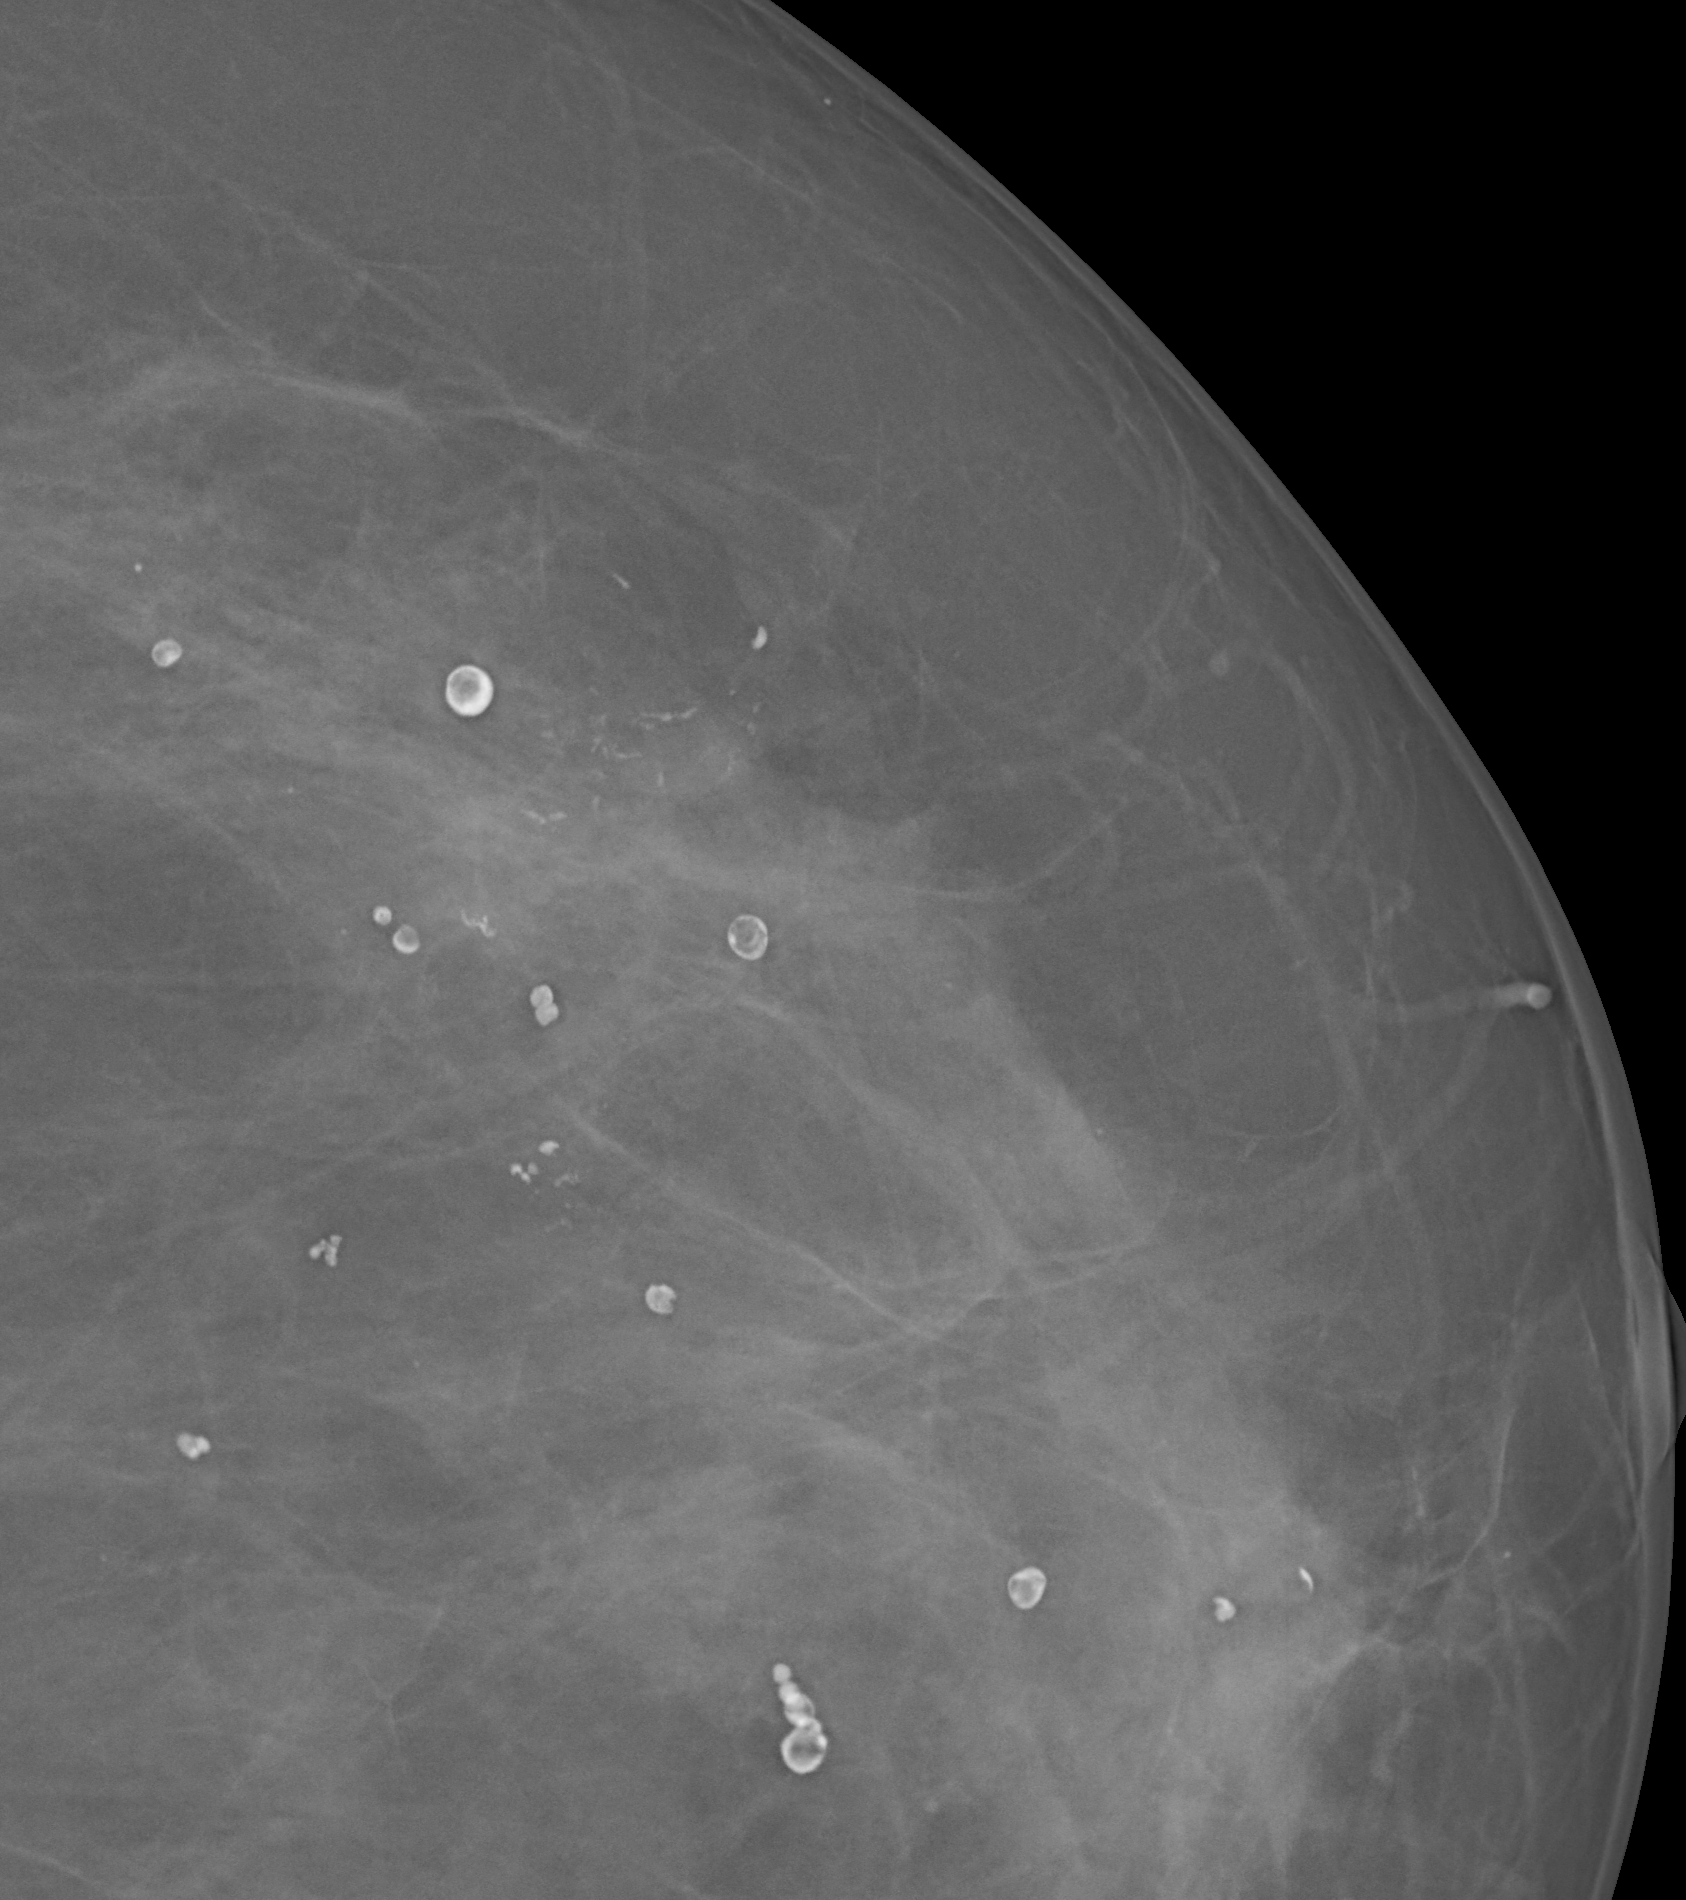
Part of a mammogram, cropped from the full view.
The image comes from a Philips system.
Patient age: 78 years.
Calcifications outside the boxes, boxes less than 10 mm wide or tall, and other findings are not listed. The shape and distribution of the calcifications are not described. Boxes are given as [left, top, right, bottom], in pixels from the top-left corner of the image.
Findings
The radiologists marked microcalcifications: [424, 676, 784, 1228].